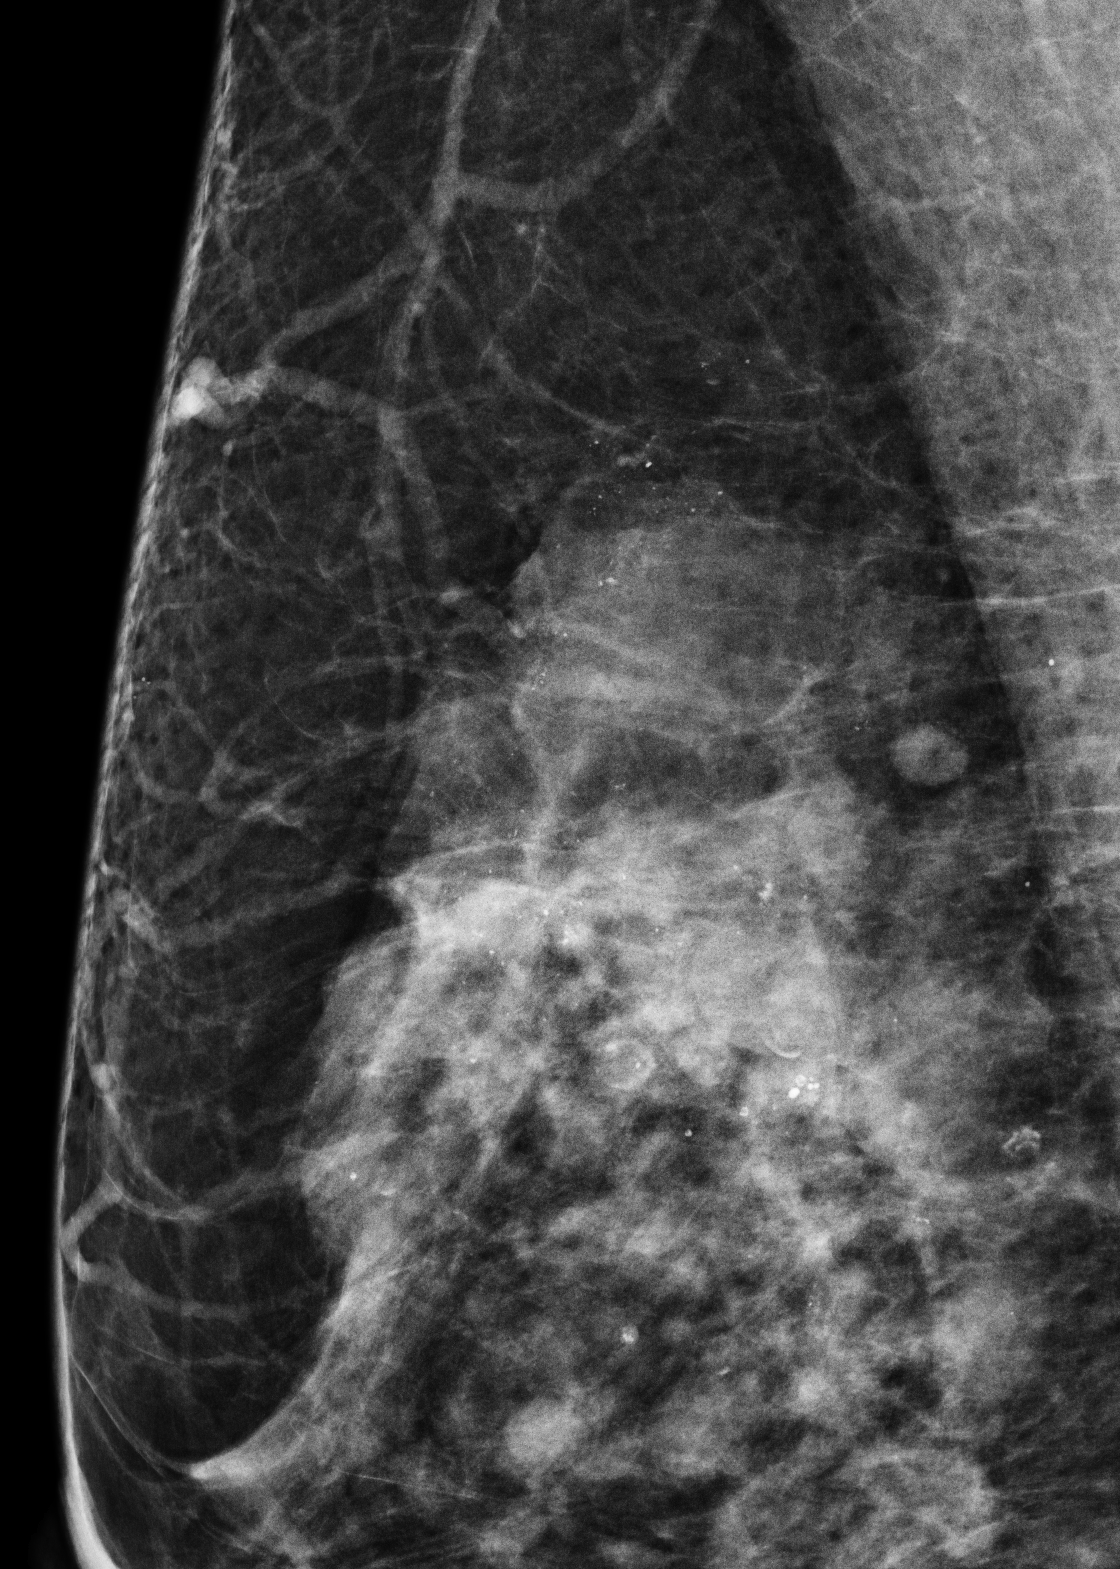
Cropped detail of a digital mammogram.
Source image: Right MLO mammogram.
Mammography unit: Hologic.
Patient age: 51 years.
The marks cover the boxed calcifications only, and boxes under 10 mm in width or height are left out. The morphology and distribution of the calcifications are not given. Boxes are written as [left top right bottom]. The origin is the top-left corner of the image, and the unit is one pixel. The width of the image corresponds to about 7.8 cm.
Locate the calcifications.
Marked: calcifications, at [500 453 701 957].
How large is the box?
Size of the box: about 14 x 35 mm (width x height).